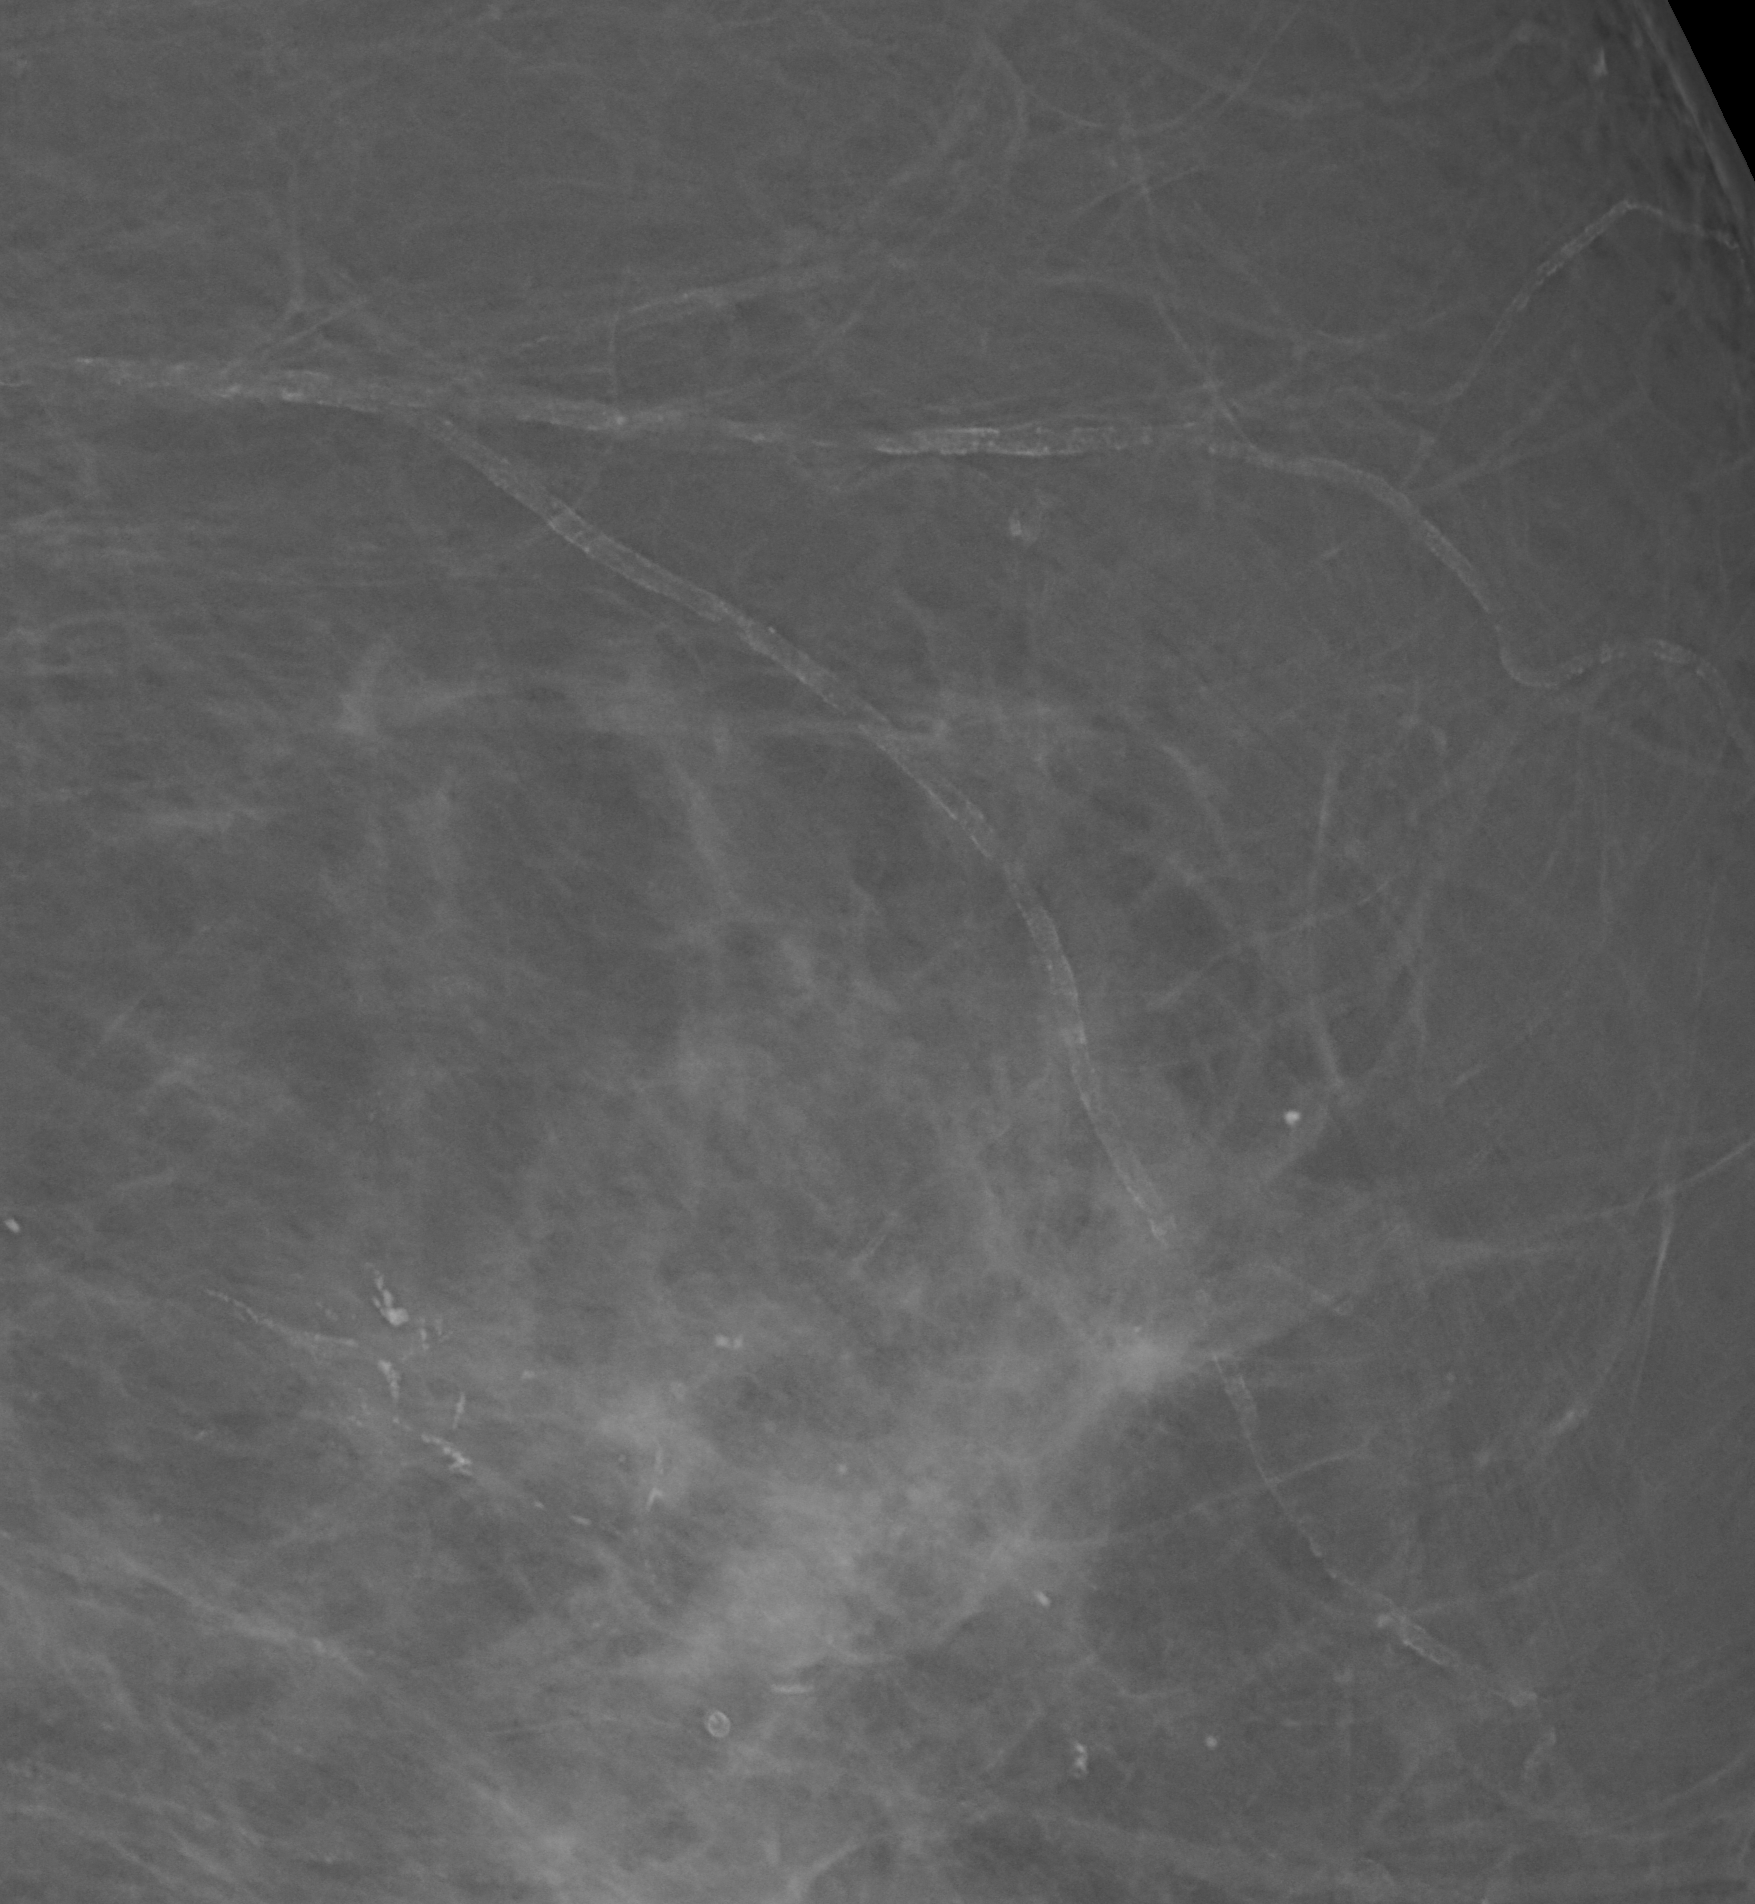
Cropped detail of a digital mammogram.
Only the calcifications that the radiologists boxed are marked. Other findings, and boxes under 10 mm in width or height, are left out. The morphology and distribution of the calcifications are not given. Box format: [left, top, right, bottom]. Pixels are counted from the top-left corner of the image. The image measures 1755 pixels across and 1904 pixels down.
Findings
Marked: microcalcifications, at [208, 1256, 736, 1571].